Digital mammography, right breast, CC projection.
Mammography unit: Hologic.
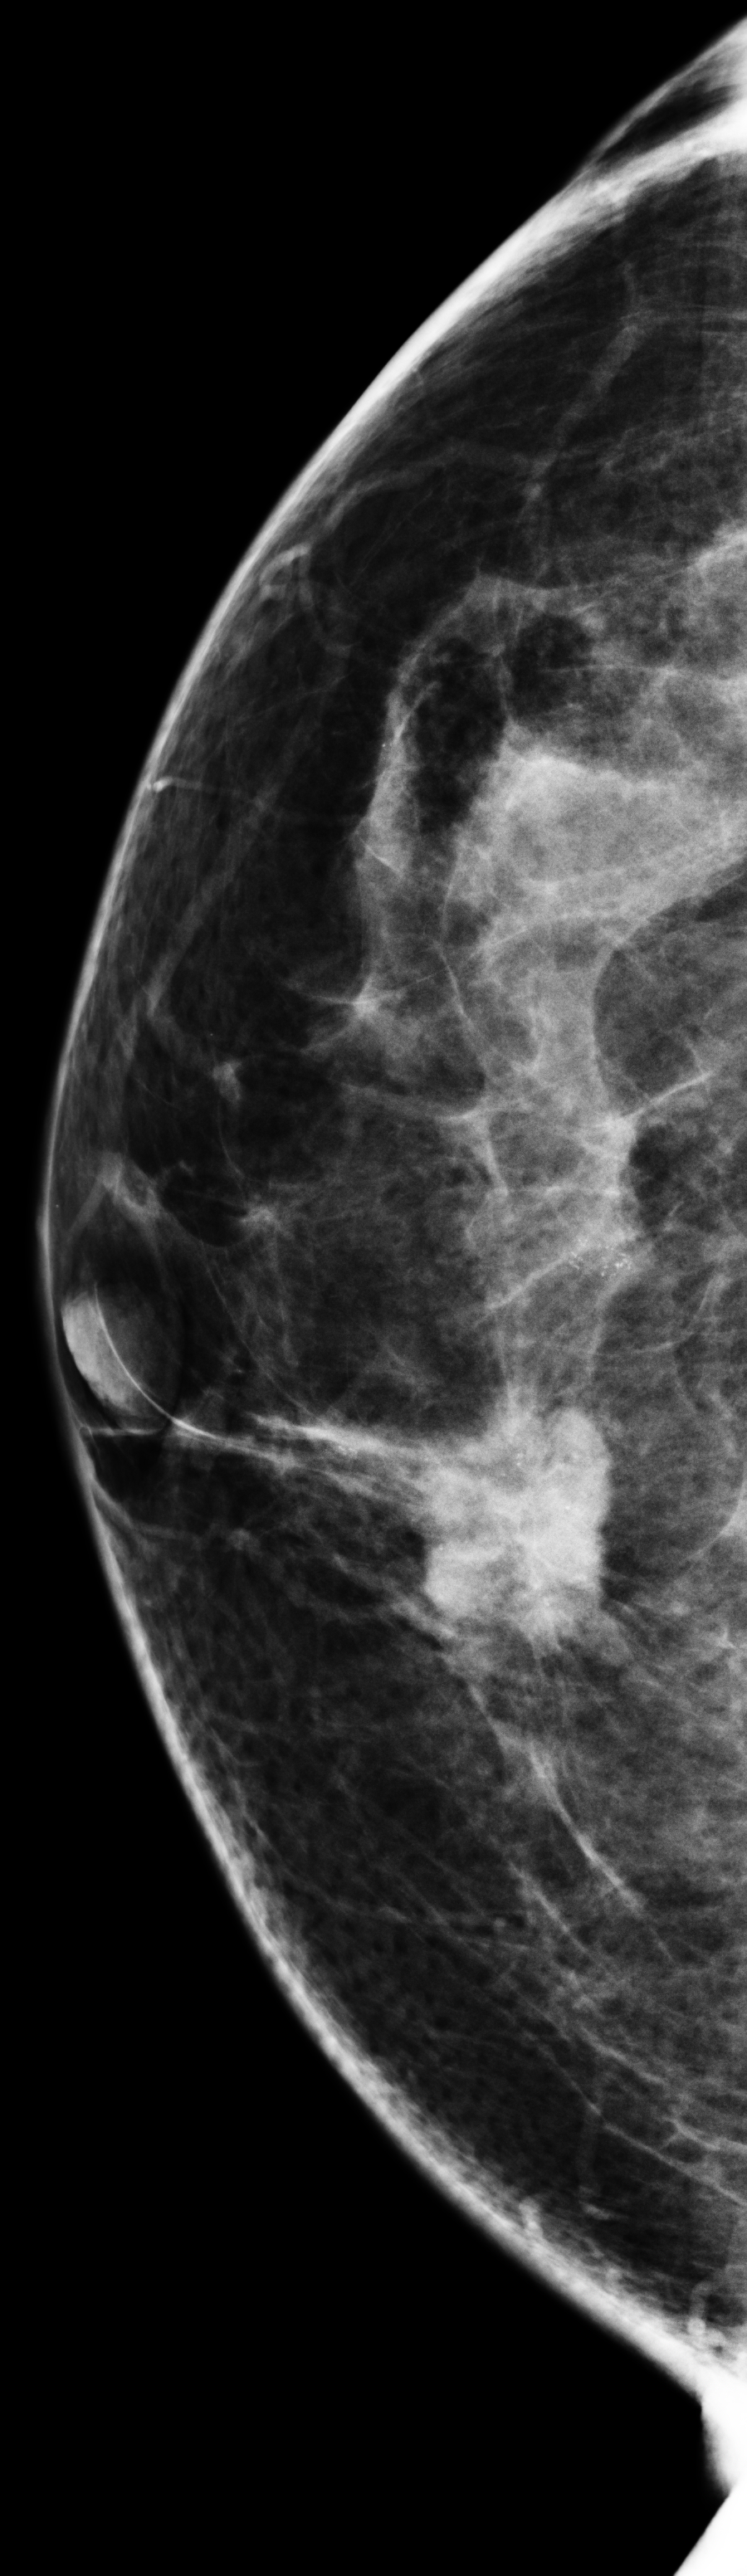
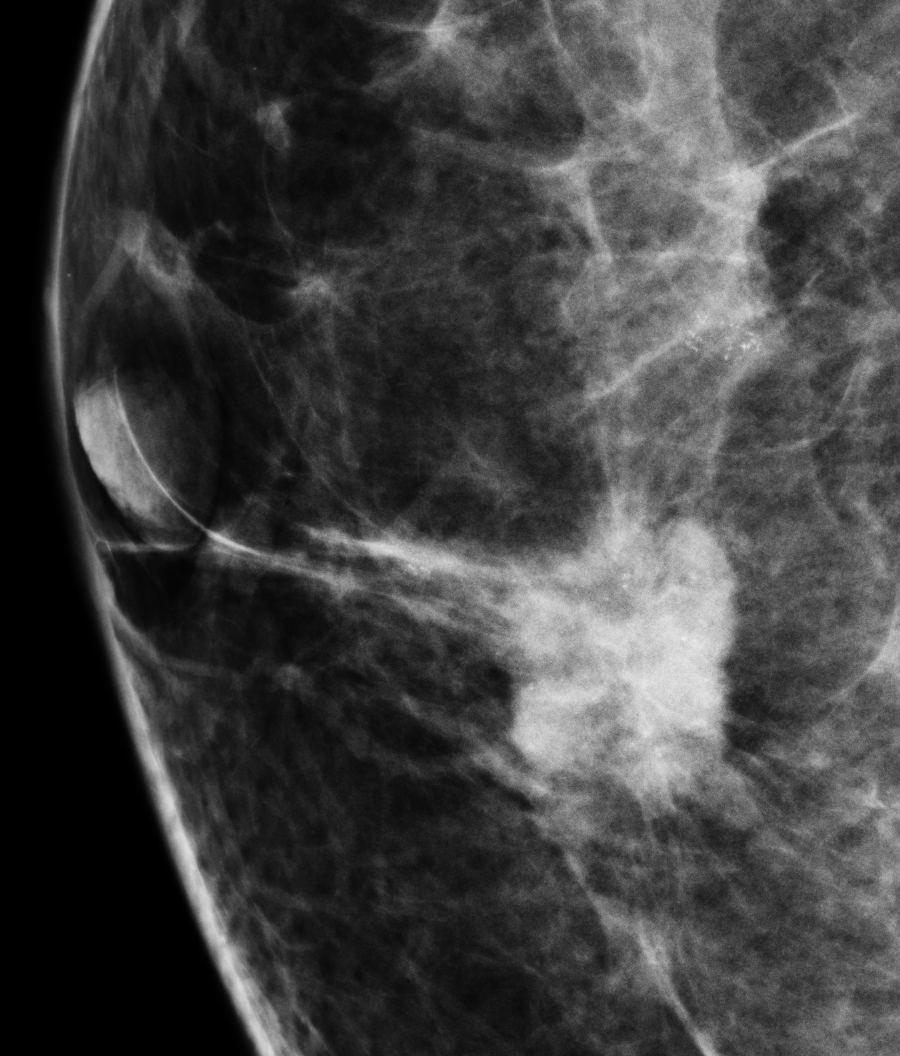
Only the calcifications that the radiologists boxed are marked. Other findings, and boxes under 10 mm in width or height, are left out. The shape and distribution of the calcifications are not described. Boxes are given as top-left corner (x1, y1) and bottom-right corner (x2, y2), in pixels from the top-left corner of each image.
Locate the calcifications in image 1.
Microcalcifications are marked in image 1 (one box): (x1=408, y1=1200, x2=691, y2=1654).
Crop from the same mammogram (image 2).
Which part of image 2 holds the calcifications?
Microcalcifications are marked in image 2 (one box): (x1=491, y1=268, x2=832, y2=815).